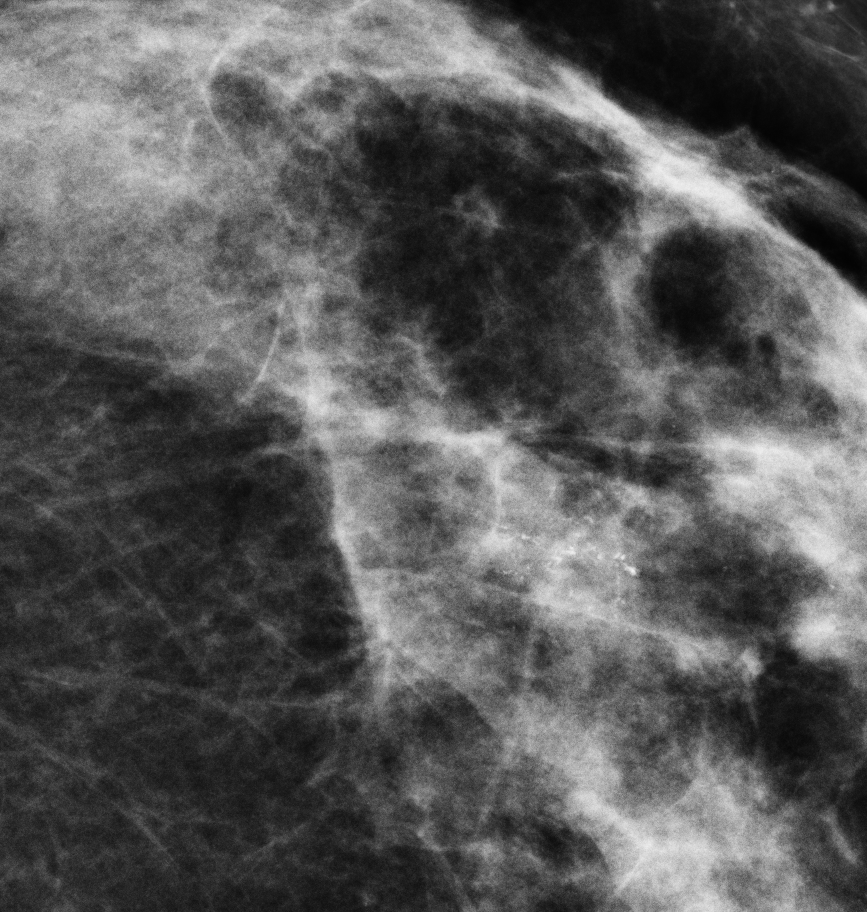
Close-up crop from a mammogram.
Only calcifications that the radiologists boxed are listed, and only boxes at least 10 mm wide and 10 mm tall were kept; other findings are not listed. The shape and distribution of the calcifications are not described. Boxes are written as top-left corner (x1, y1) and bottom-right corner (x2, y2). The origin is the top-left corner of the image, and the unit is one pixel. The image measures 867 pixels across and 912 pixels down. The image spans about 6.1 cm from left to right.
Microcalcifications are marked (one box): {"x1": 458, "y1": 486, "x2": 665, "y2": 636}.
Size of the box: about 14 x 11 mm (width x height).